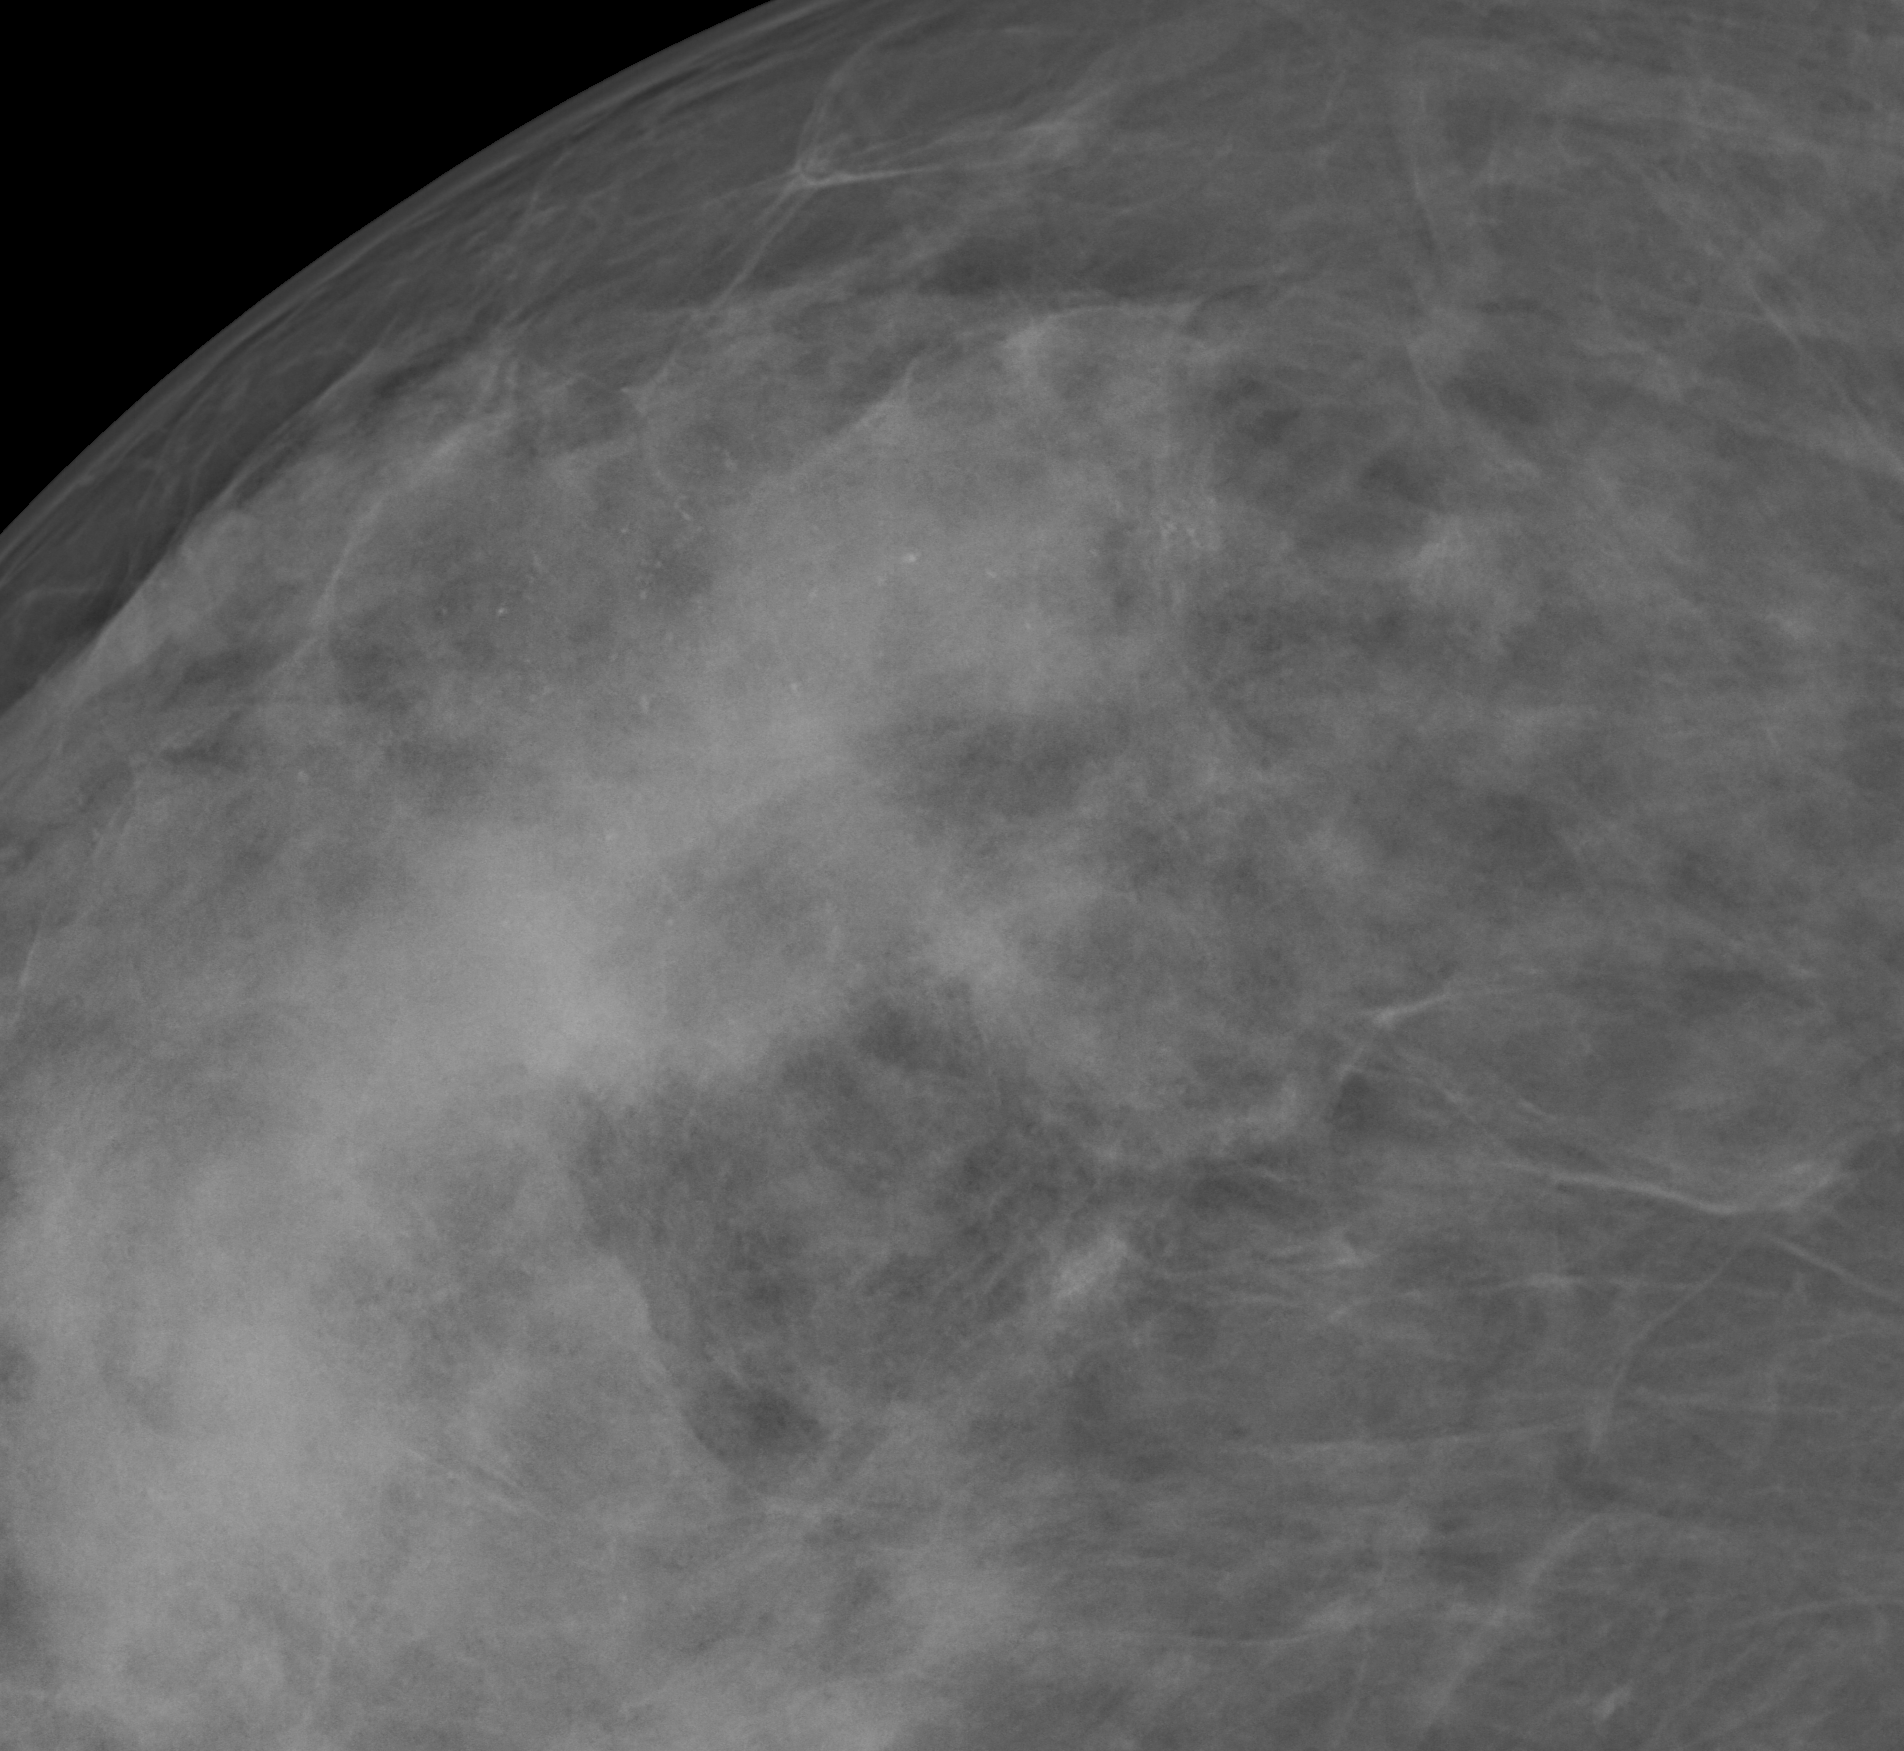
This image is cropped from a mammogram.
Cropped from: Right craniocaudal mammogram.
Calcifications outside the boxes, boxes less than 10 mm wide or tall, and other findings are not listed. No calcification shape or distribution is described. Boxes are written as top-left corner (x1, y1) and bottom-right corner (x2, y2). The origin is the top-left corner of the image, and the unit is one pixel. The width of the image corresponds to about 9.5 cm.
{"finding": "calcifications", "boxes": [{"x1": 451, "y1": 464, "x2": 1247, "y2": 912}], "box_sizes": ["40 x 22 mm"]}